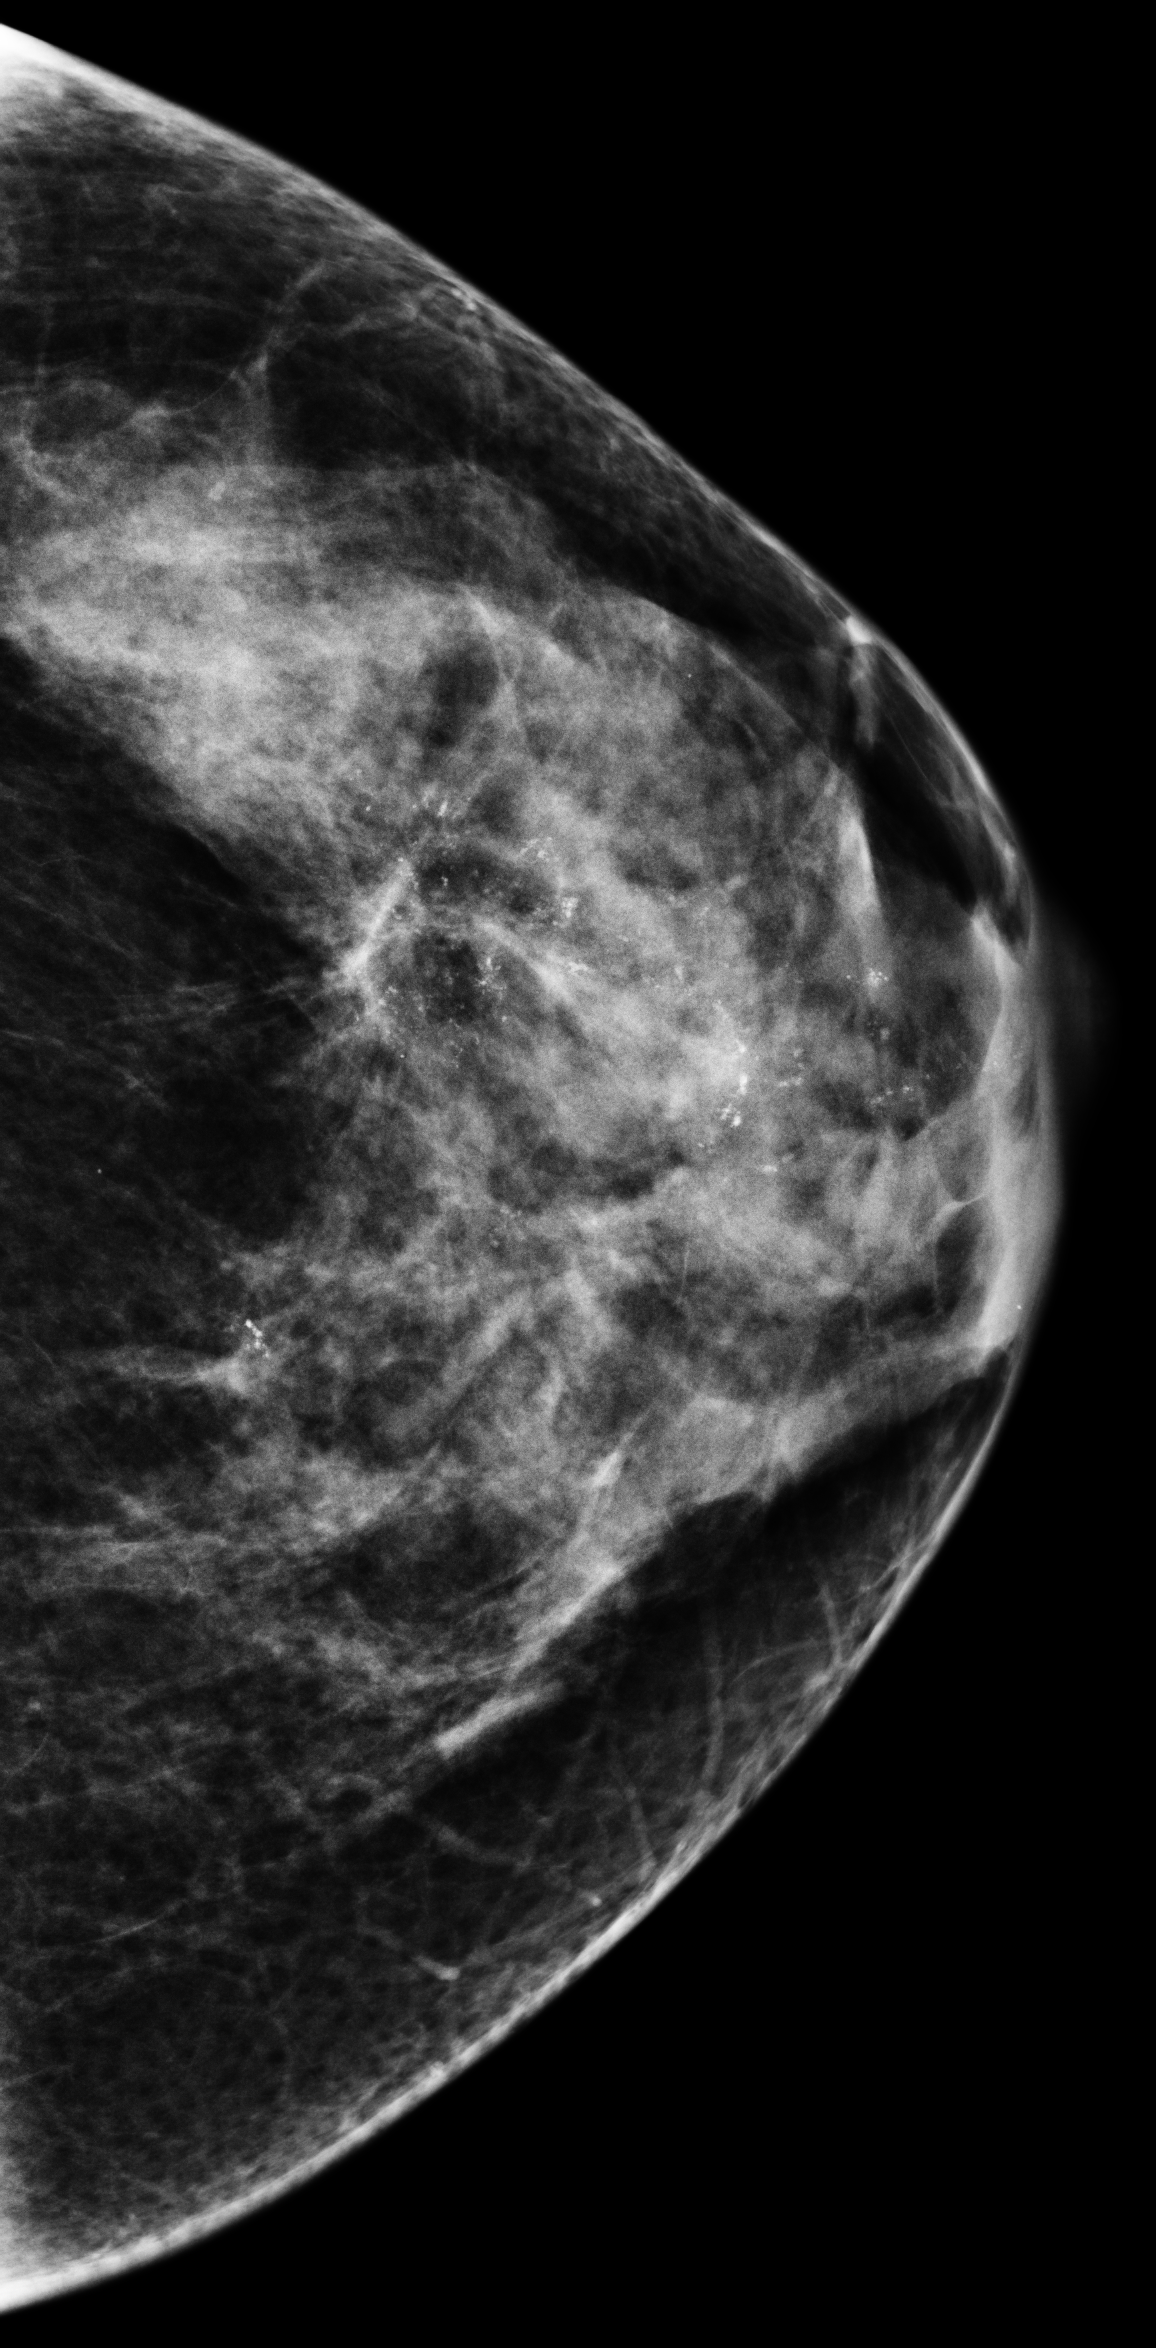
Digital mammography, left breast, craniocaudal (CC) projection.
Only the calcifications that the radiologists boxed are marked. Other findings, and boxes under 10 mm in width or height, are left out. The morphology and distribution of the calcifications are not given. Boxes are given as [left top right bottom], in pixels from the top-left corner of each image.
In image 1, two boxes mark calcifications, at [291 777 609 1010] and [669 956 921 1190].
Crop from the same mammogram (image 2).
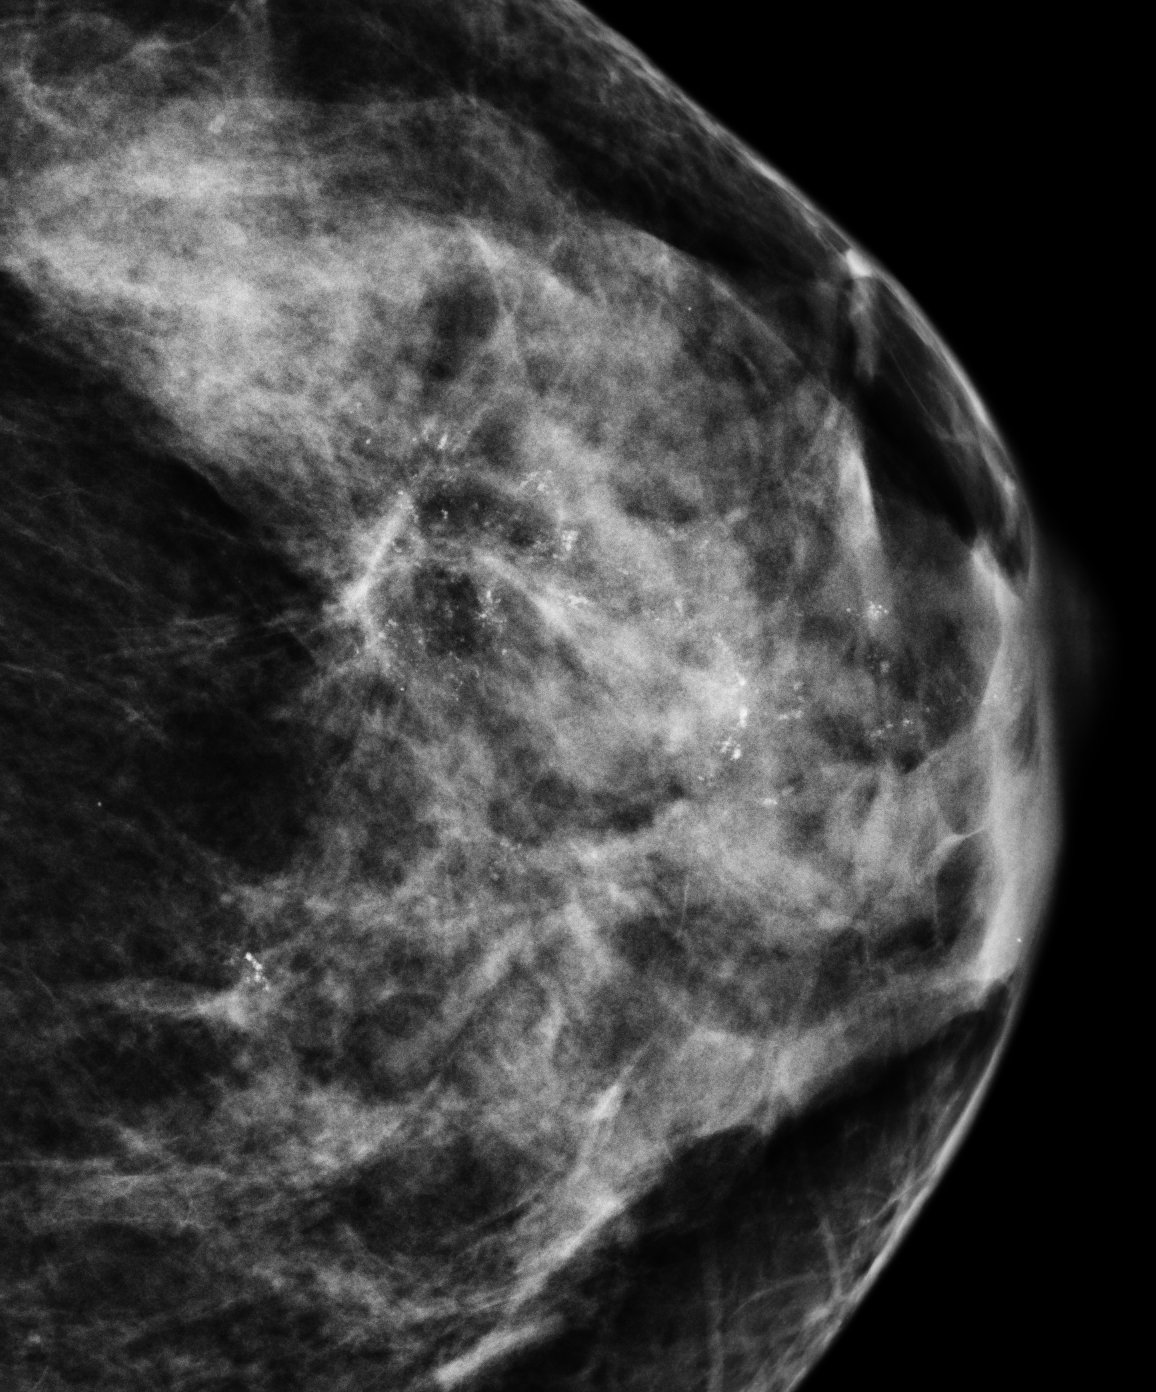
Marked in image 2: calcifications, at [291 410 609 643] and [669 589 921 823].